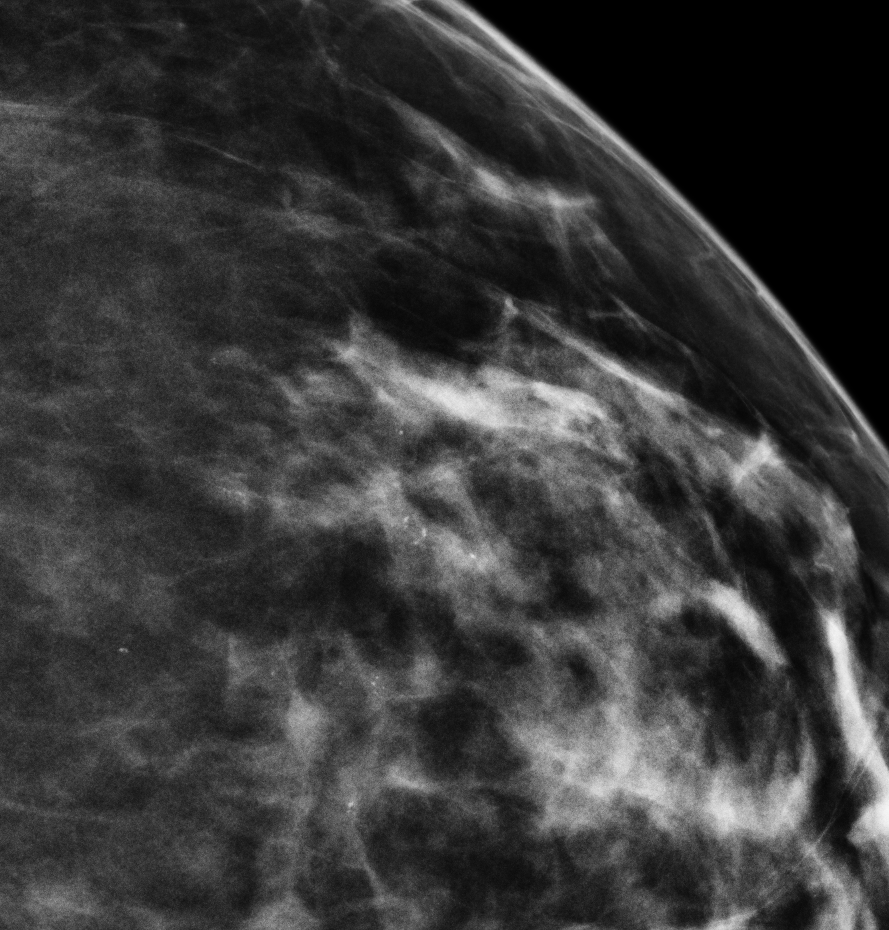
Close-up crop from a mammogram.
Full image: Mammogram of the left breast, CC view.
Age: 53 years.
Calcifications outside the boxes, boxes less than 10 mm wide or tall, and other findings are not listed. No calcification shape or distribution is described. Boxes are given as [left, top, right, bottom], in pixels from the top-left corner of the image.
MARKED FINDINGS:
Marked: microcalcifications, at [284, 394, 574, 597].